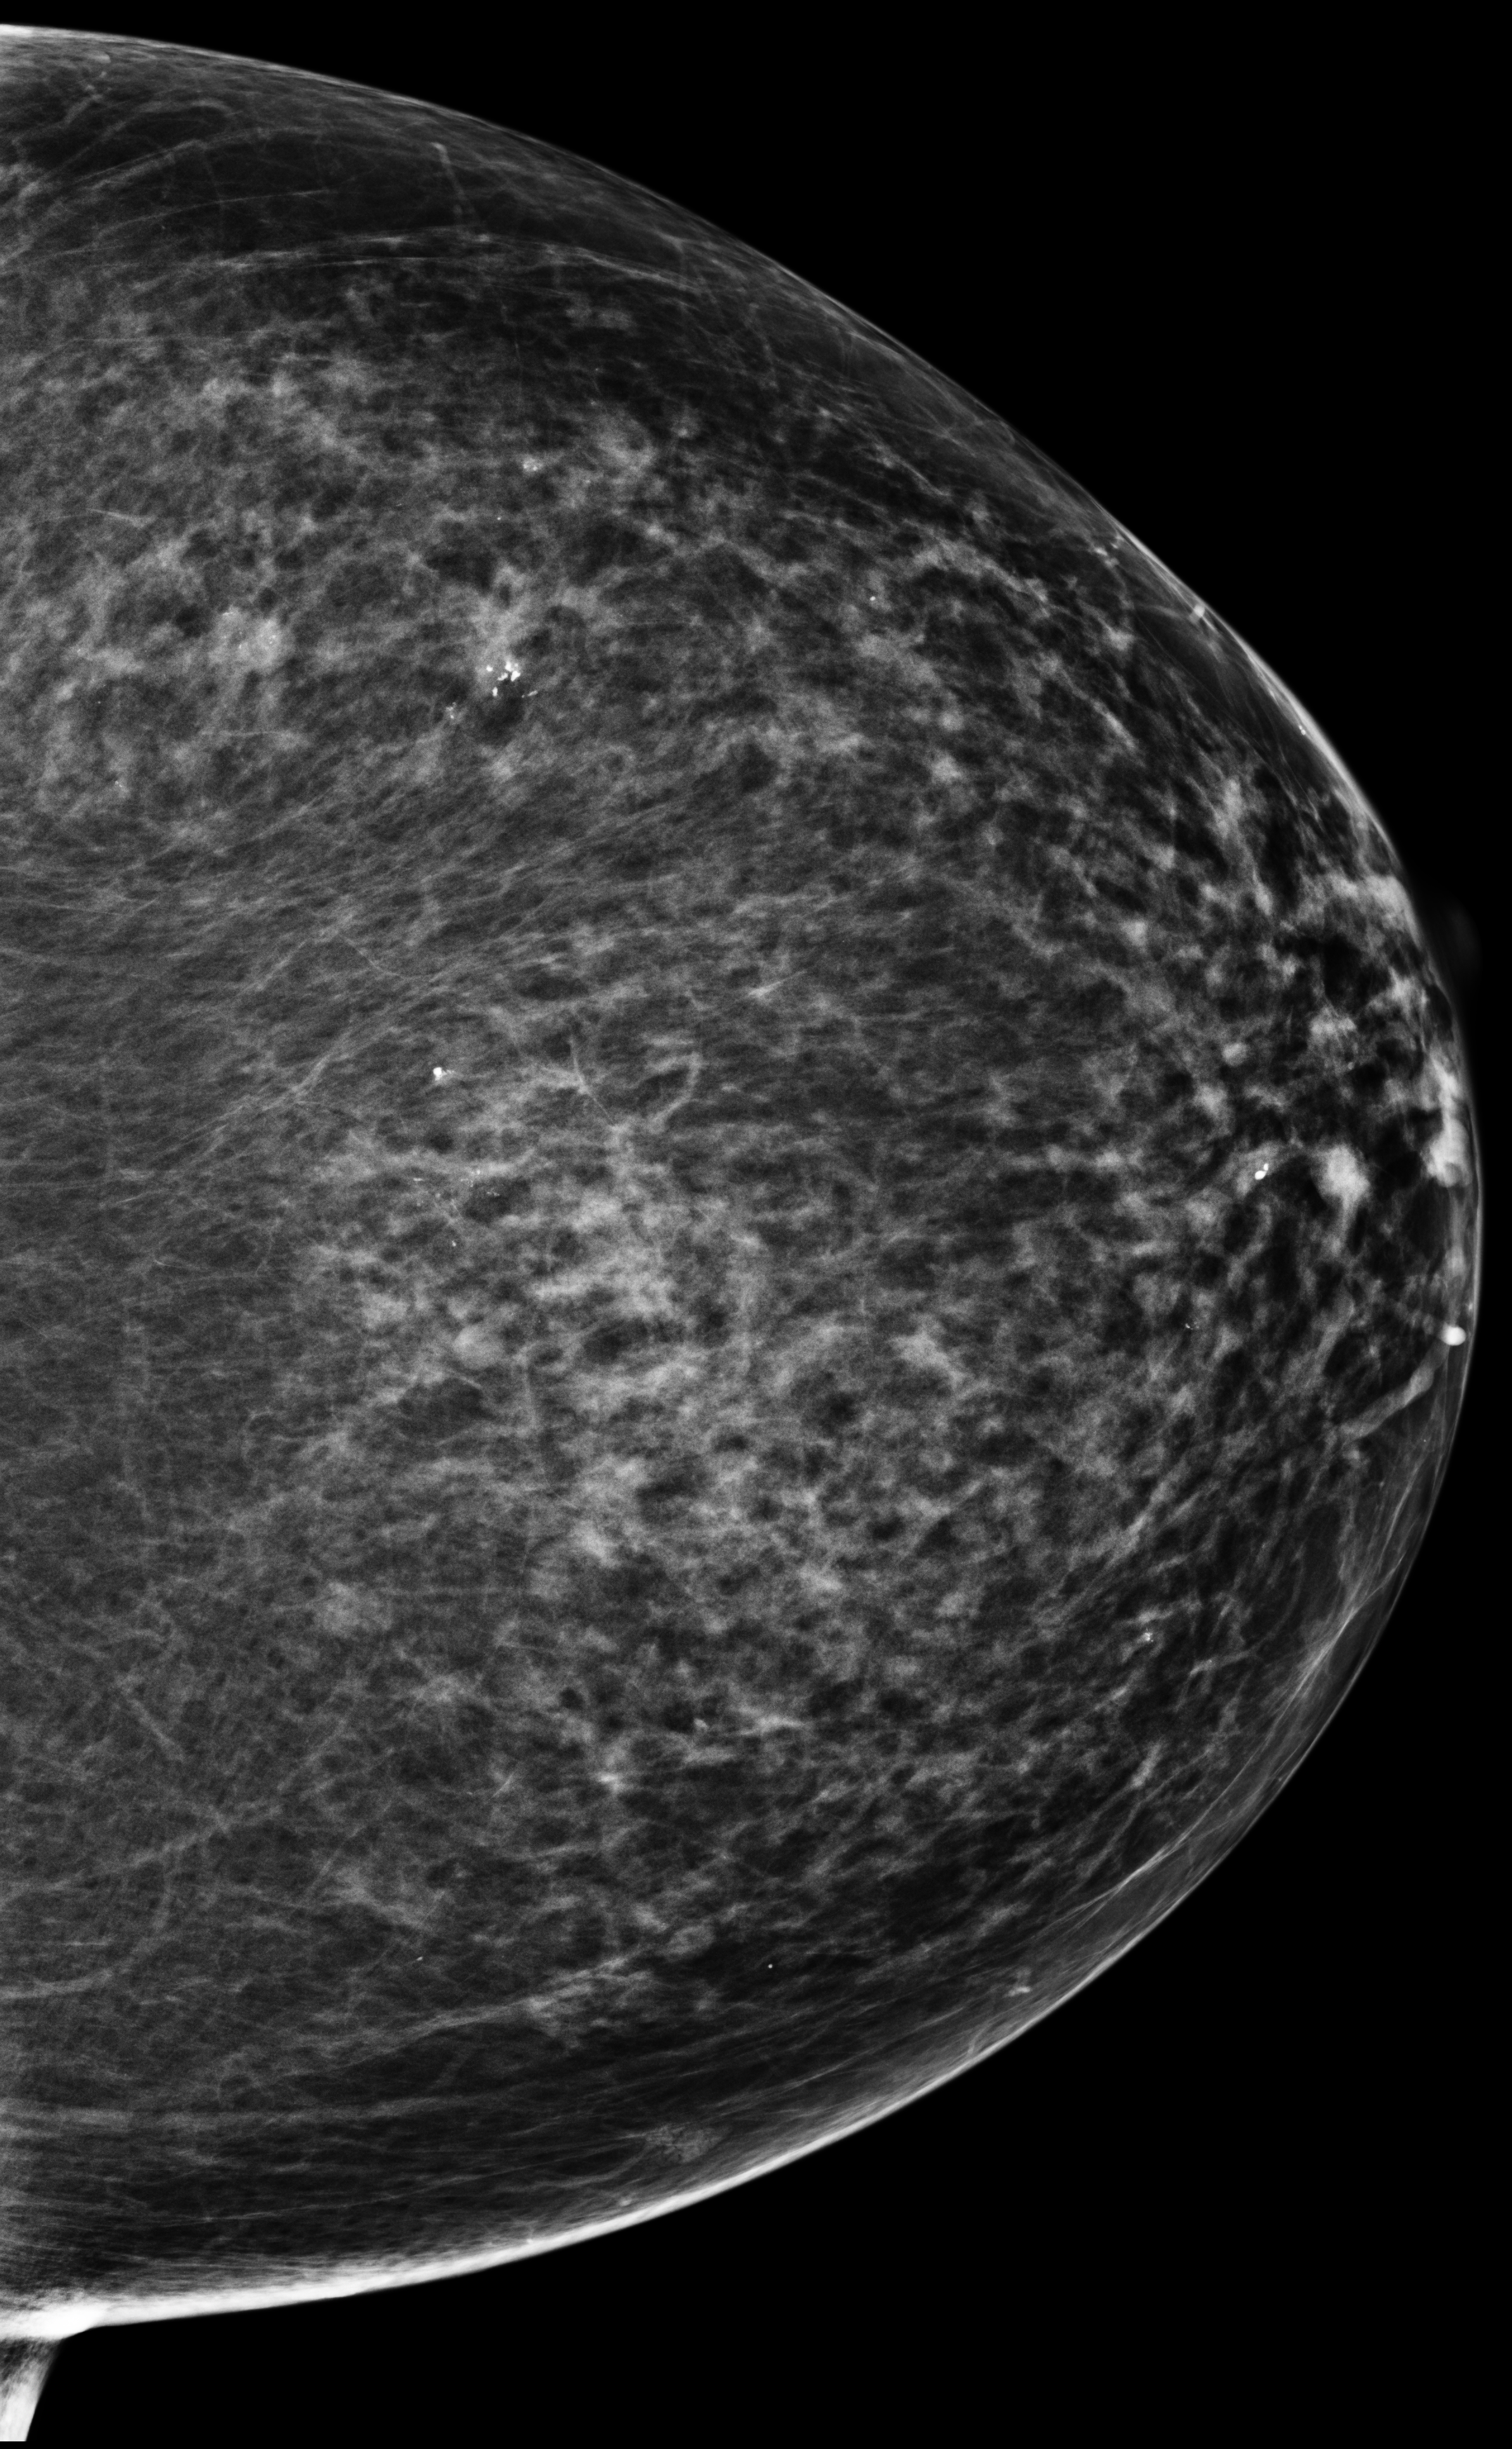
Mammogram of the left breast, CC view.
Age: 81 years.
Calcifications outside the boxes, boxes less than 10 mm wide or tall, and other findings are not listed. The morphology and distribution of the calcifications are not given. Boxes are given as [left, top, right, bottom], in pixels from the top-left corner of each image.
Marked microcalcifications in image 1: [196, 593, 319, 695]; [398, 1150, 522, 1243]; [447, 622, 555, 717]
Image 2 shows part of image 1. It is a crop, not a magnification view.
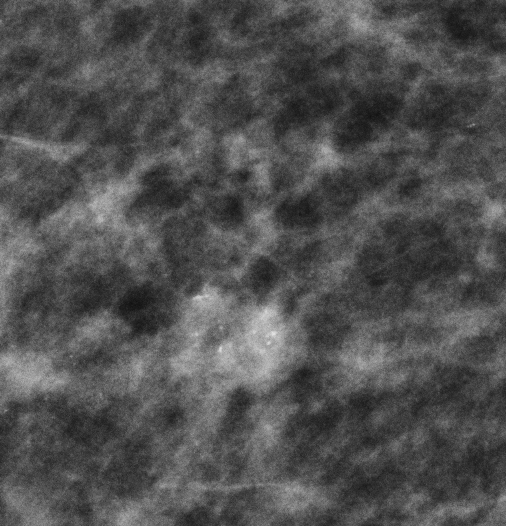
Marked microcalcifications in image 2: [150, 265, 345, 425]
Image 2 contains the first of the boxes listed for image 1.
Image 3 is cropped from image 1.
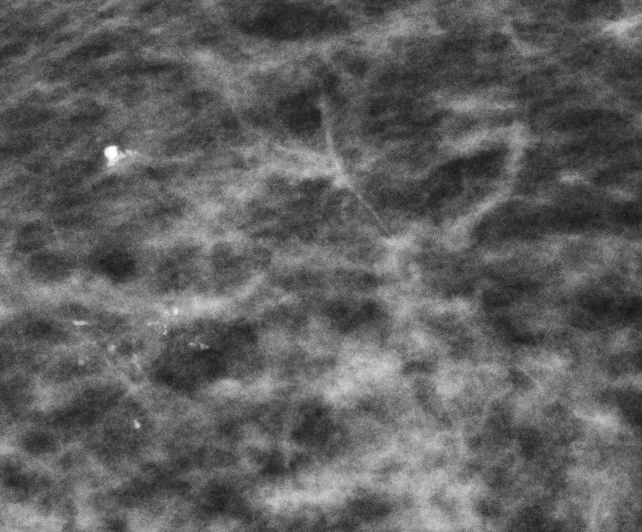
Marked microcalcifications in image 3: [49, 276, 245, 424]
Image 3 contains the second of the boxes listed for image 1.
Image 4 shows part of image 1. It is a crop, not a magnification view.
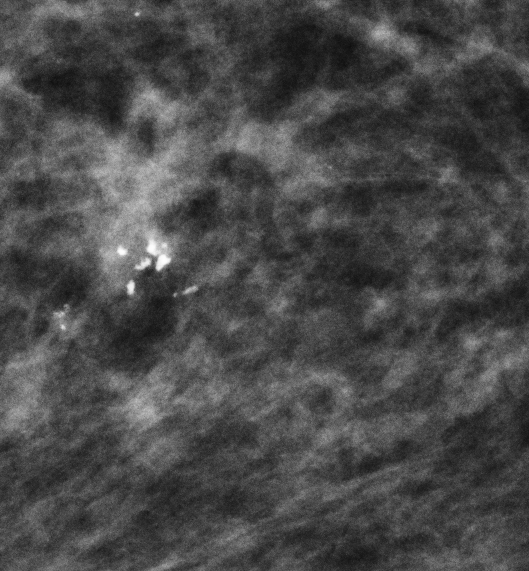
Marked microcalcifications in image 4: [55, 178, 225, 328]
Image 4 contains the third of the boxes listed for image 1.